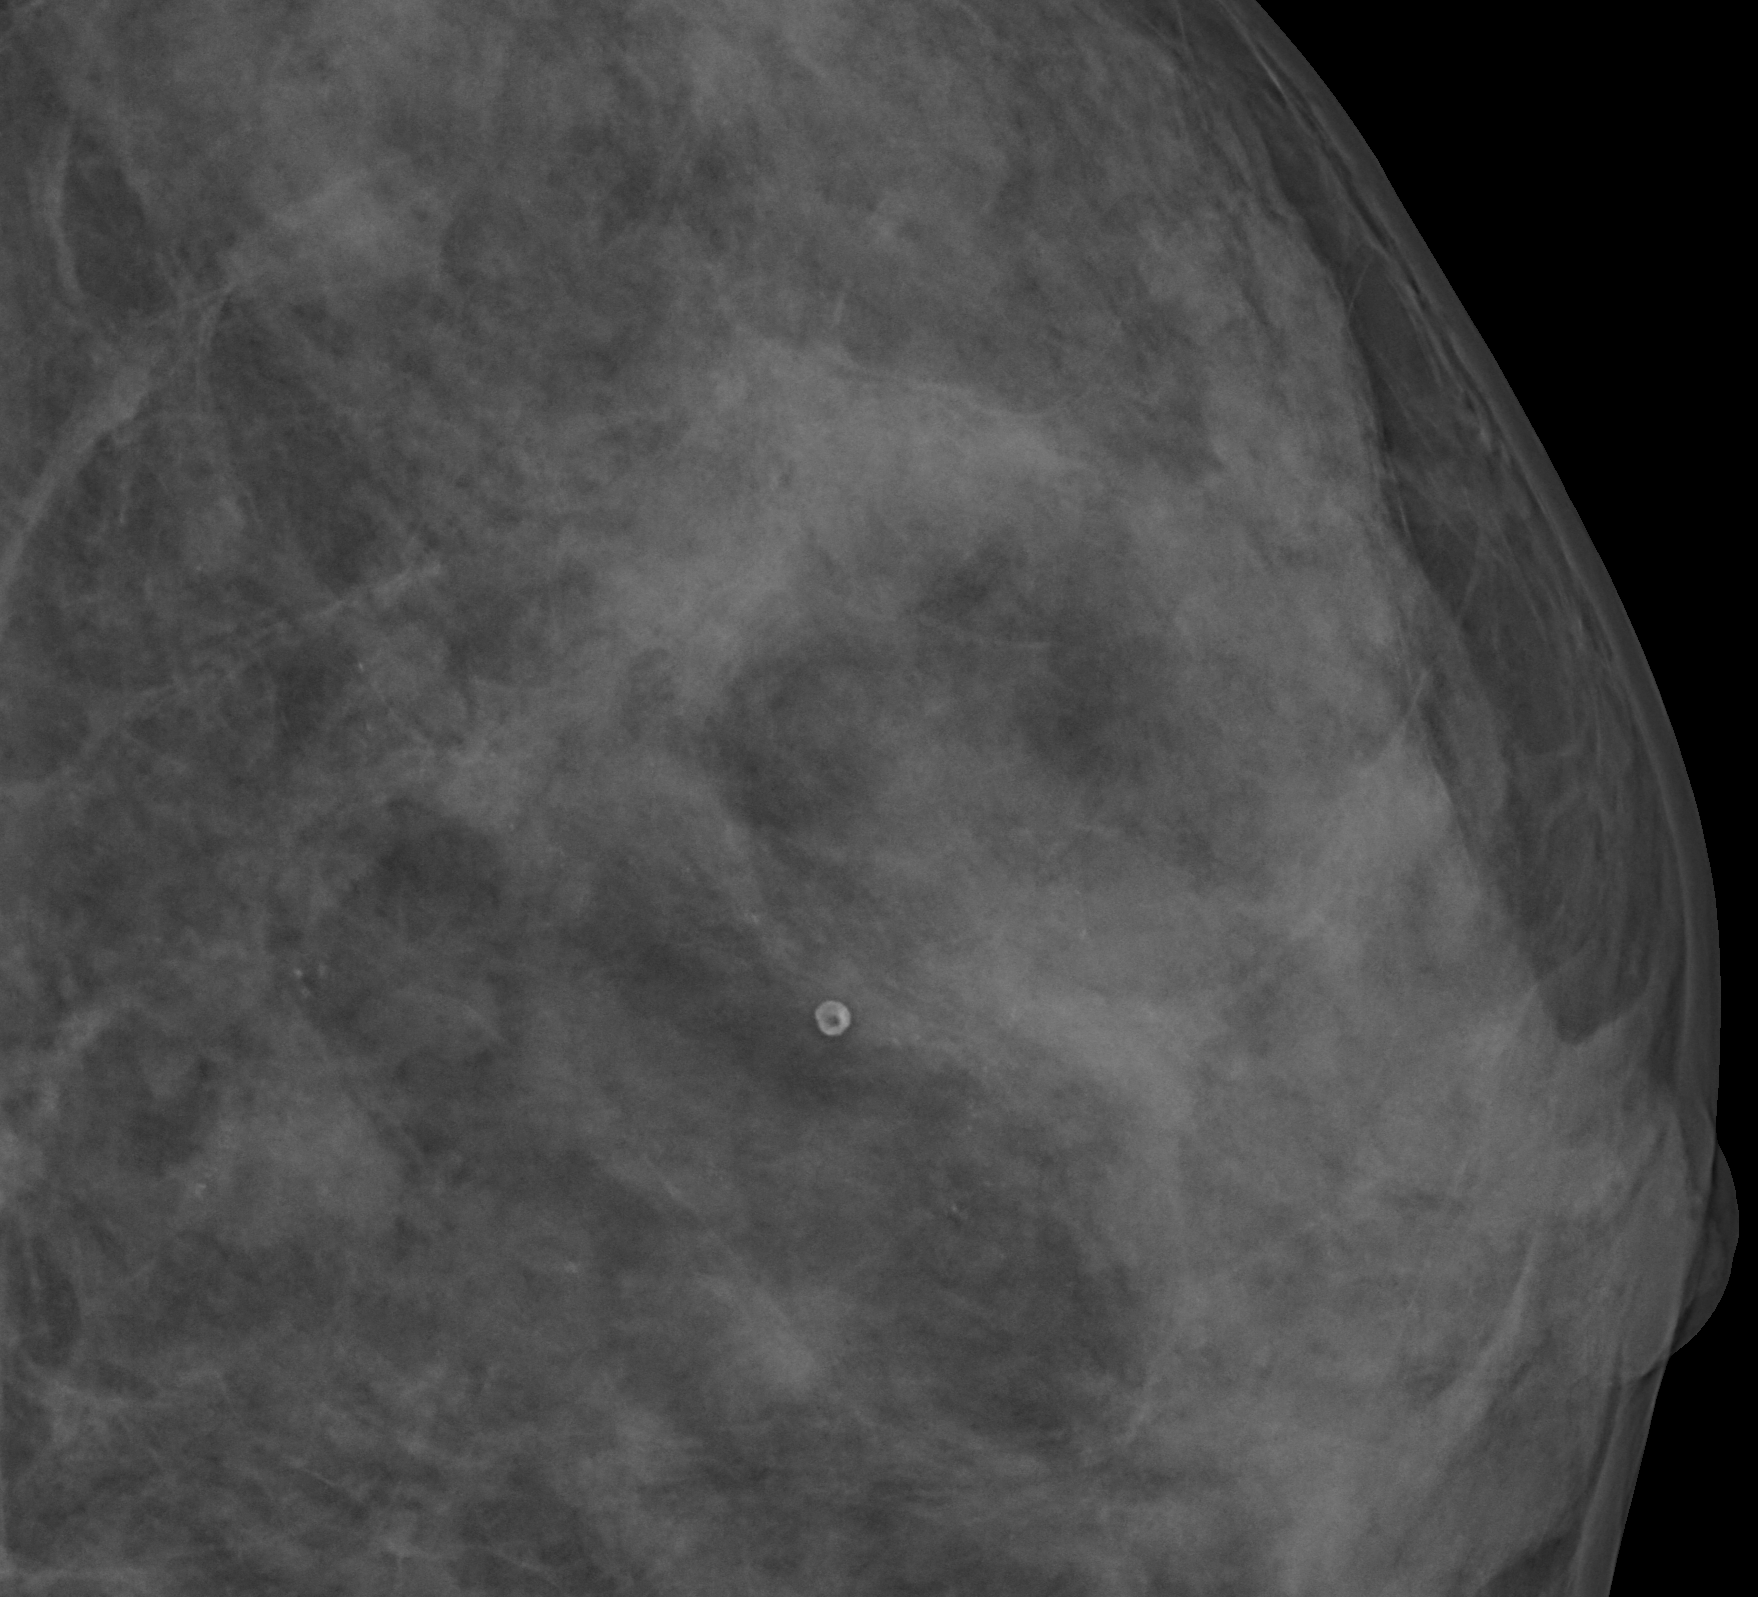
Close-up crop from a mammogram.
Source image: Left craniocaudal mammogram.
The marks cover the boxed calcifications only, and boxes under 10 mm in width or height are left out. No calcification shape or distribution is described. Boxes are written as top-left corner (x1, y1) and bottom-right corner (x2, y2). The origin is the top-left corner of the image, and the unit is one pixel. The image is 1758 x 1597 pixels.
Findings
The radiologists marked microcalcifications: {"x1": 168, "y1": 614, "x2": 581, "y2": 1236}.